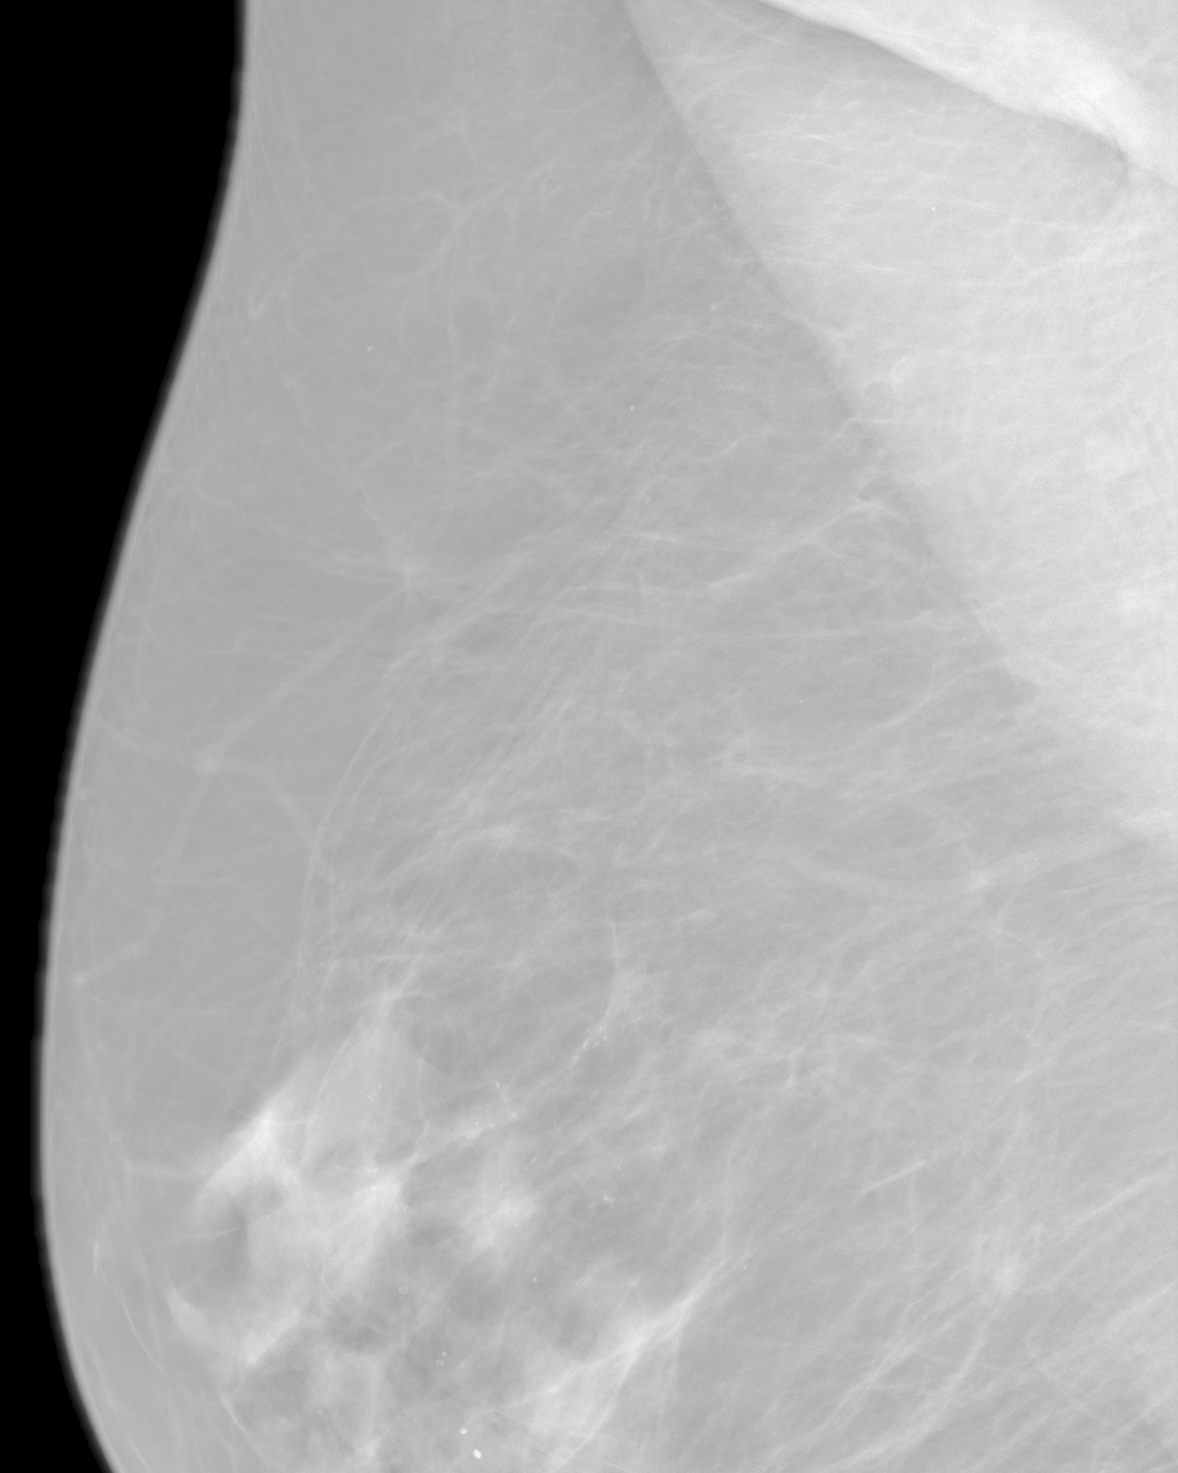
This image is cropped from a mammogram.
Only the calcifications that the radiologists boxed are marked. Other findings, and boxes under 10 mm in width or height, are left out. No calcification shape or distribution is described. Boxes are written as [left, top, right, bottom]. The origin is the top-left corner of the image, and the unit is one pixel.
Calcifications are marked (one box): [300, 886, 716, 1410].